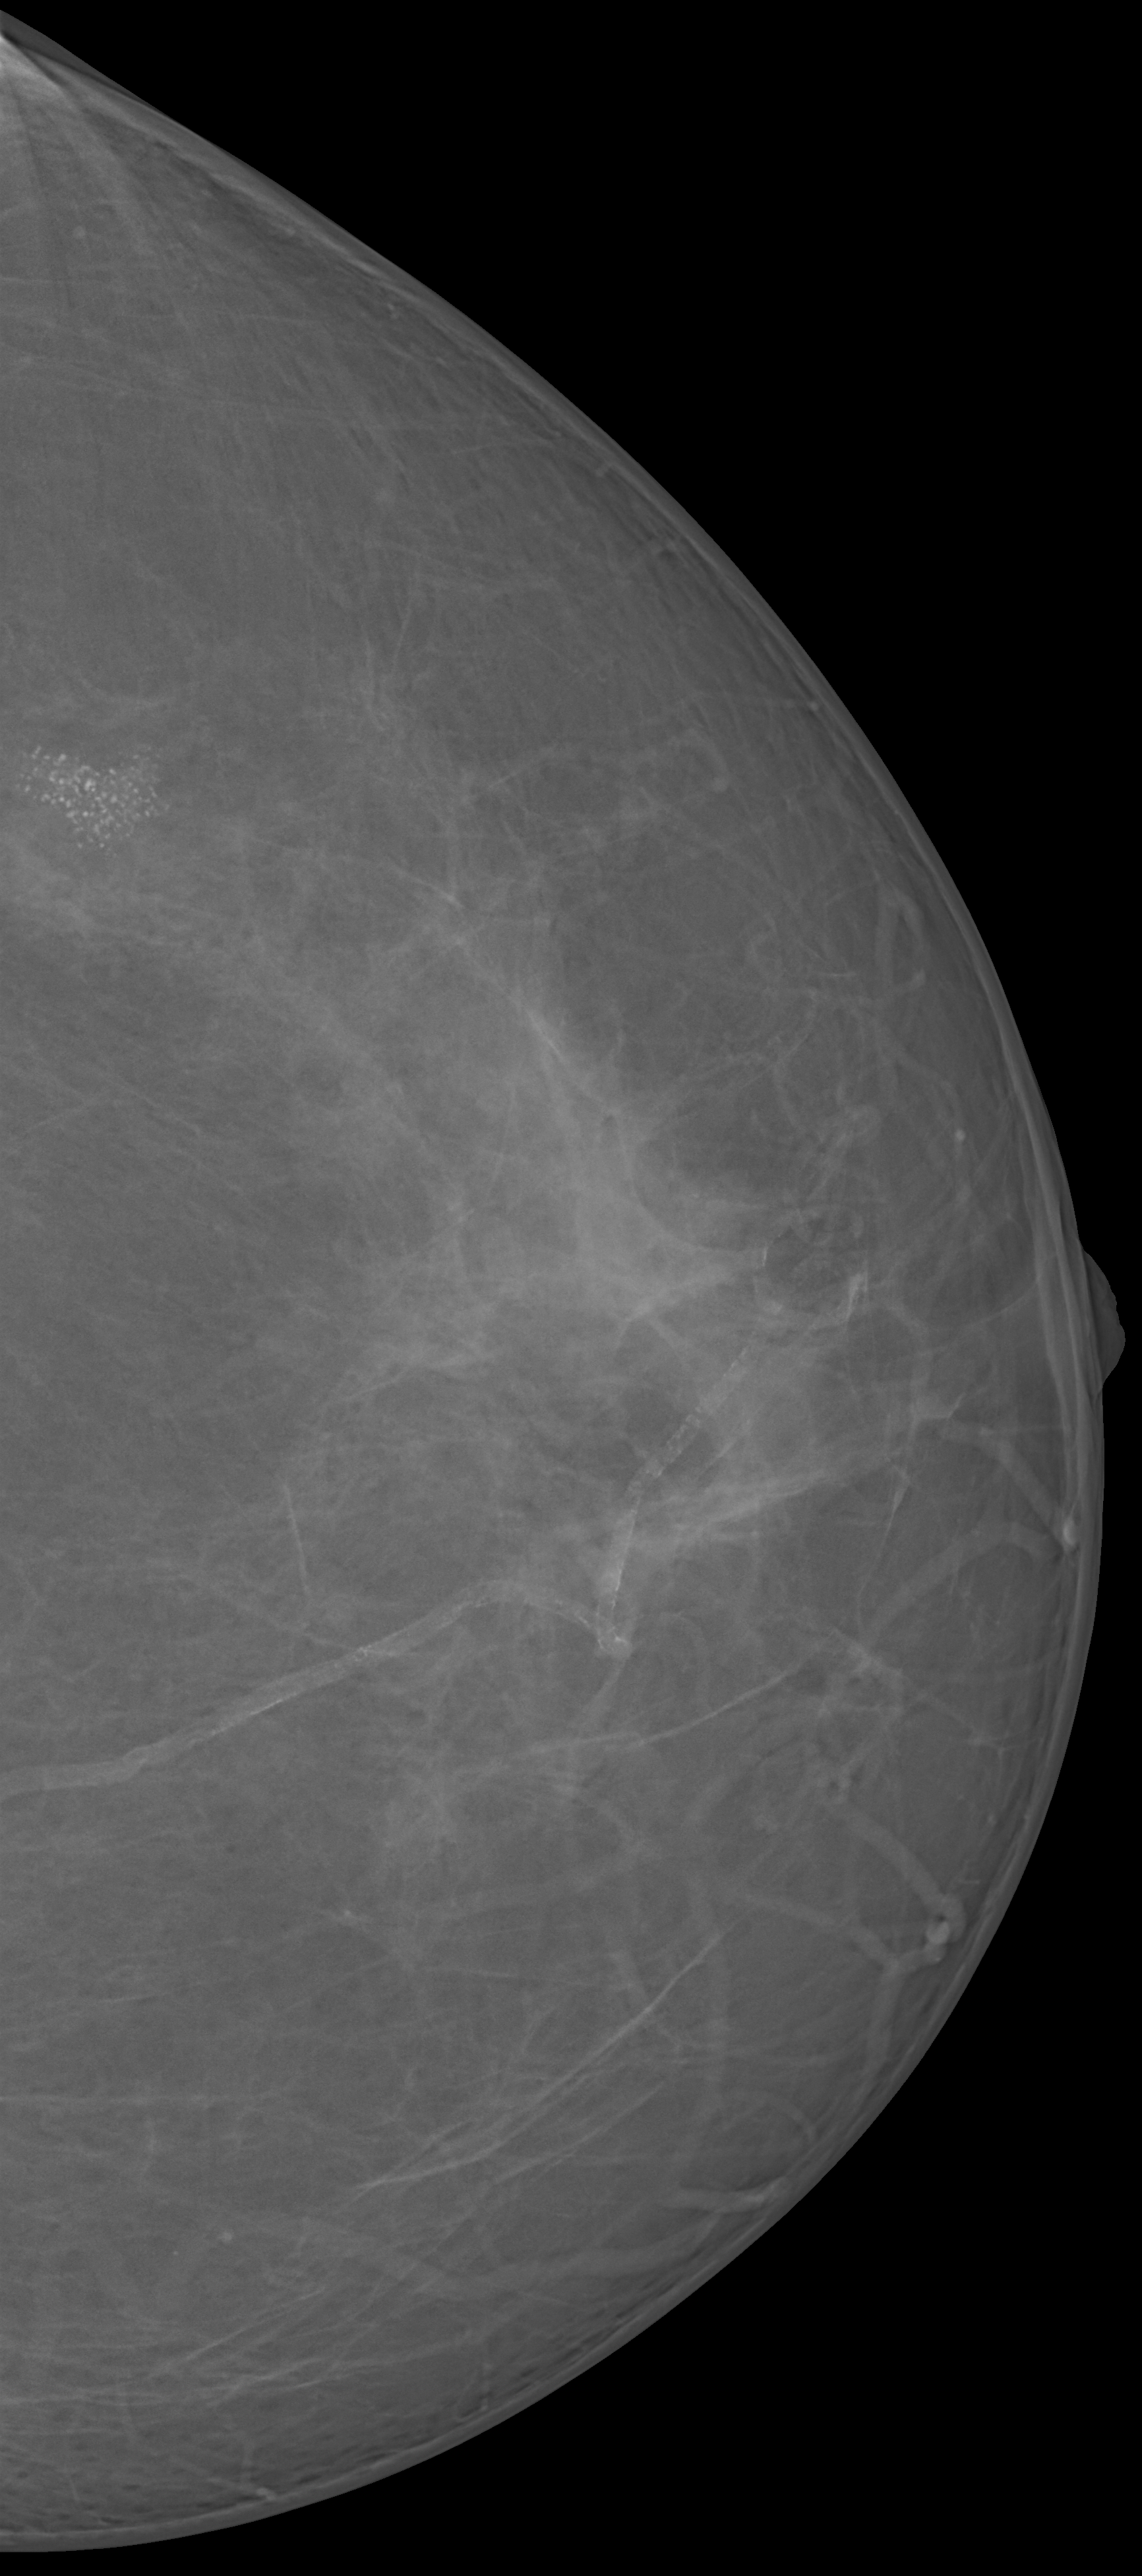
Craniocaudal view, left breast, digital mammogram.
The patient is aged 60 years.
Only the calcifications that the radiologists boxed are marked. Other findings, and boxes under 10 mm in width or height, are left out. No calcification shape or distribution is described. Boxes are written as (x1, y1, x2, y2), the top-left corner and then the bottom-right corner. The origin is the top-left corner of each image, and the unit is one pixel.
Marked microcalcifications in image 1: (13, 738, 190, 870)
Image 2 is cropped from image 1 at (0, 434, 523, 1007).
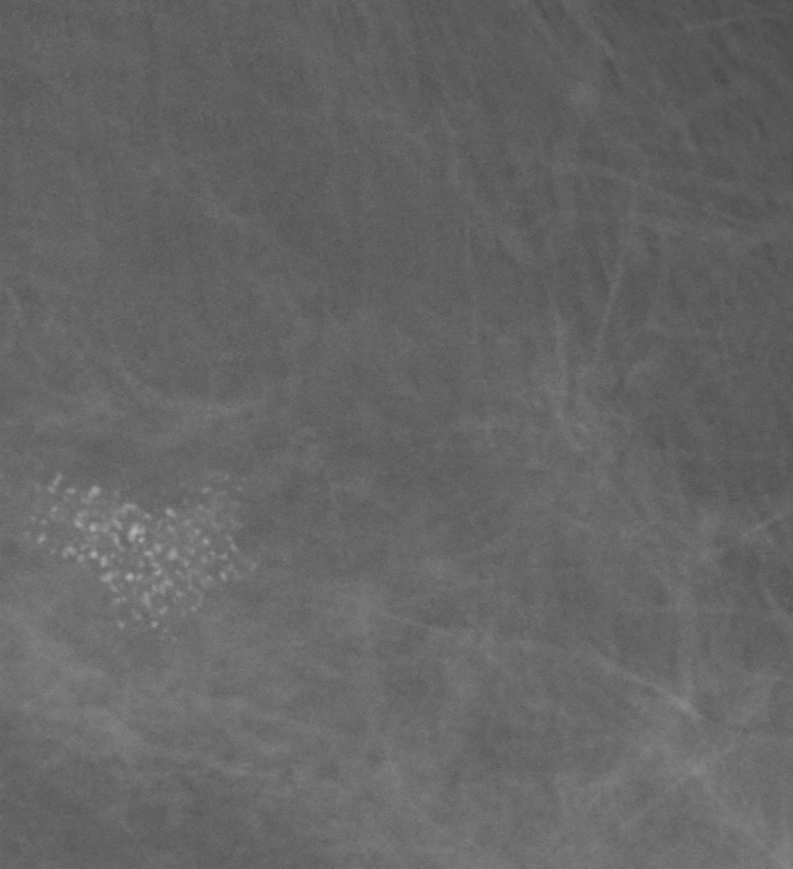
Marked microcalcifications in image 2: (19, 461, 288, 662)